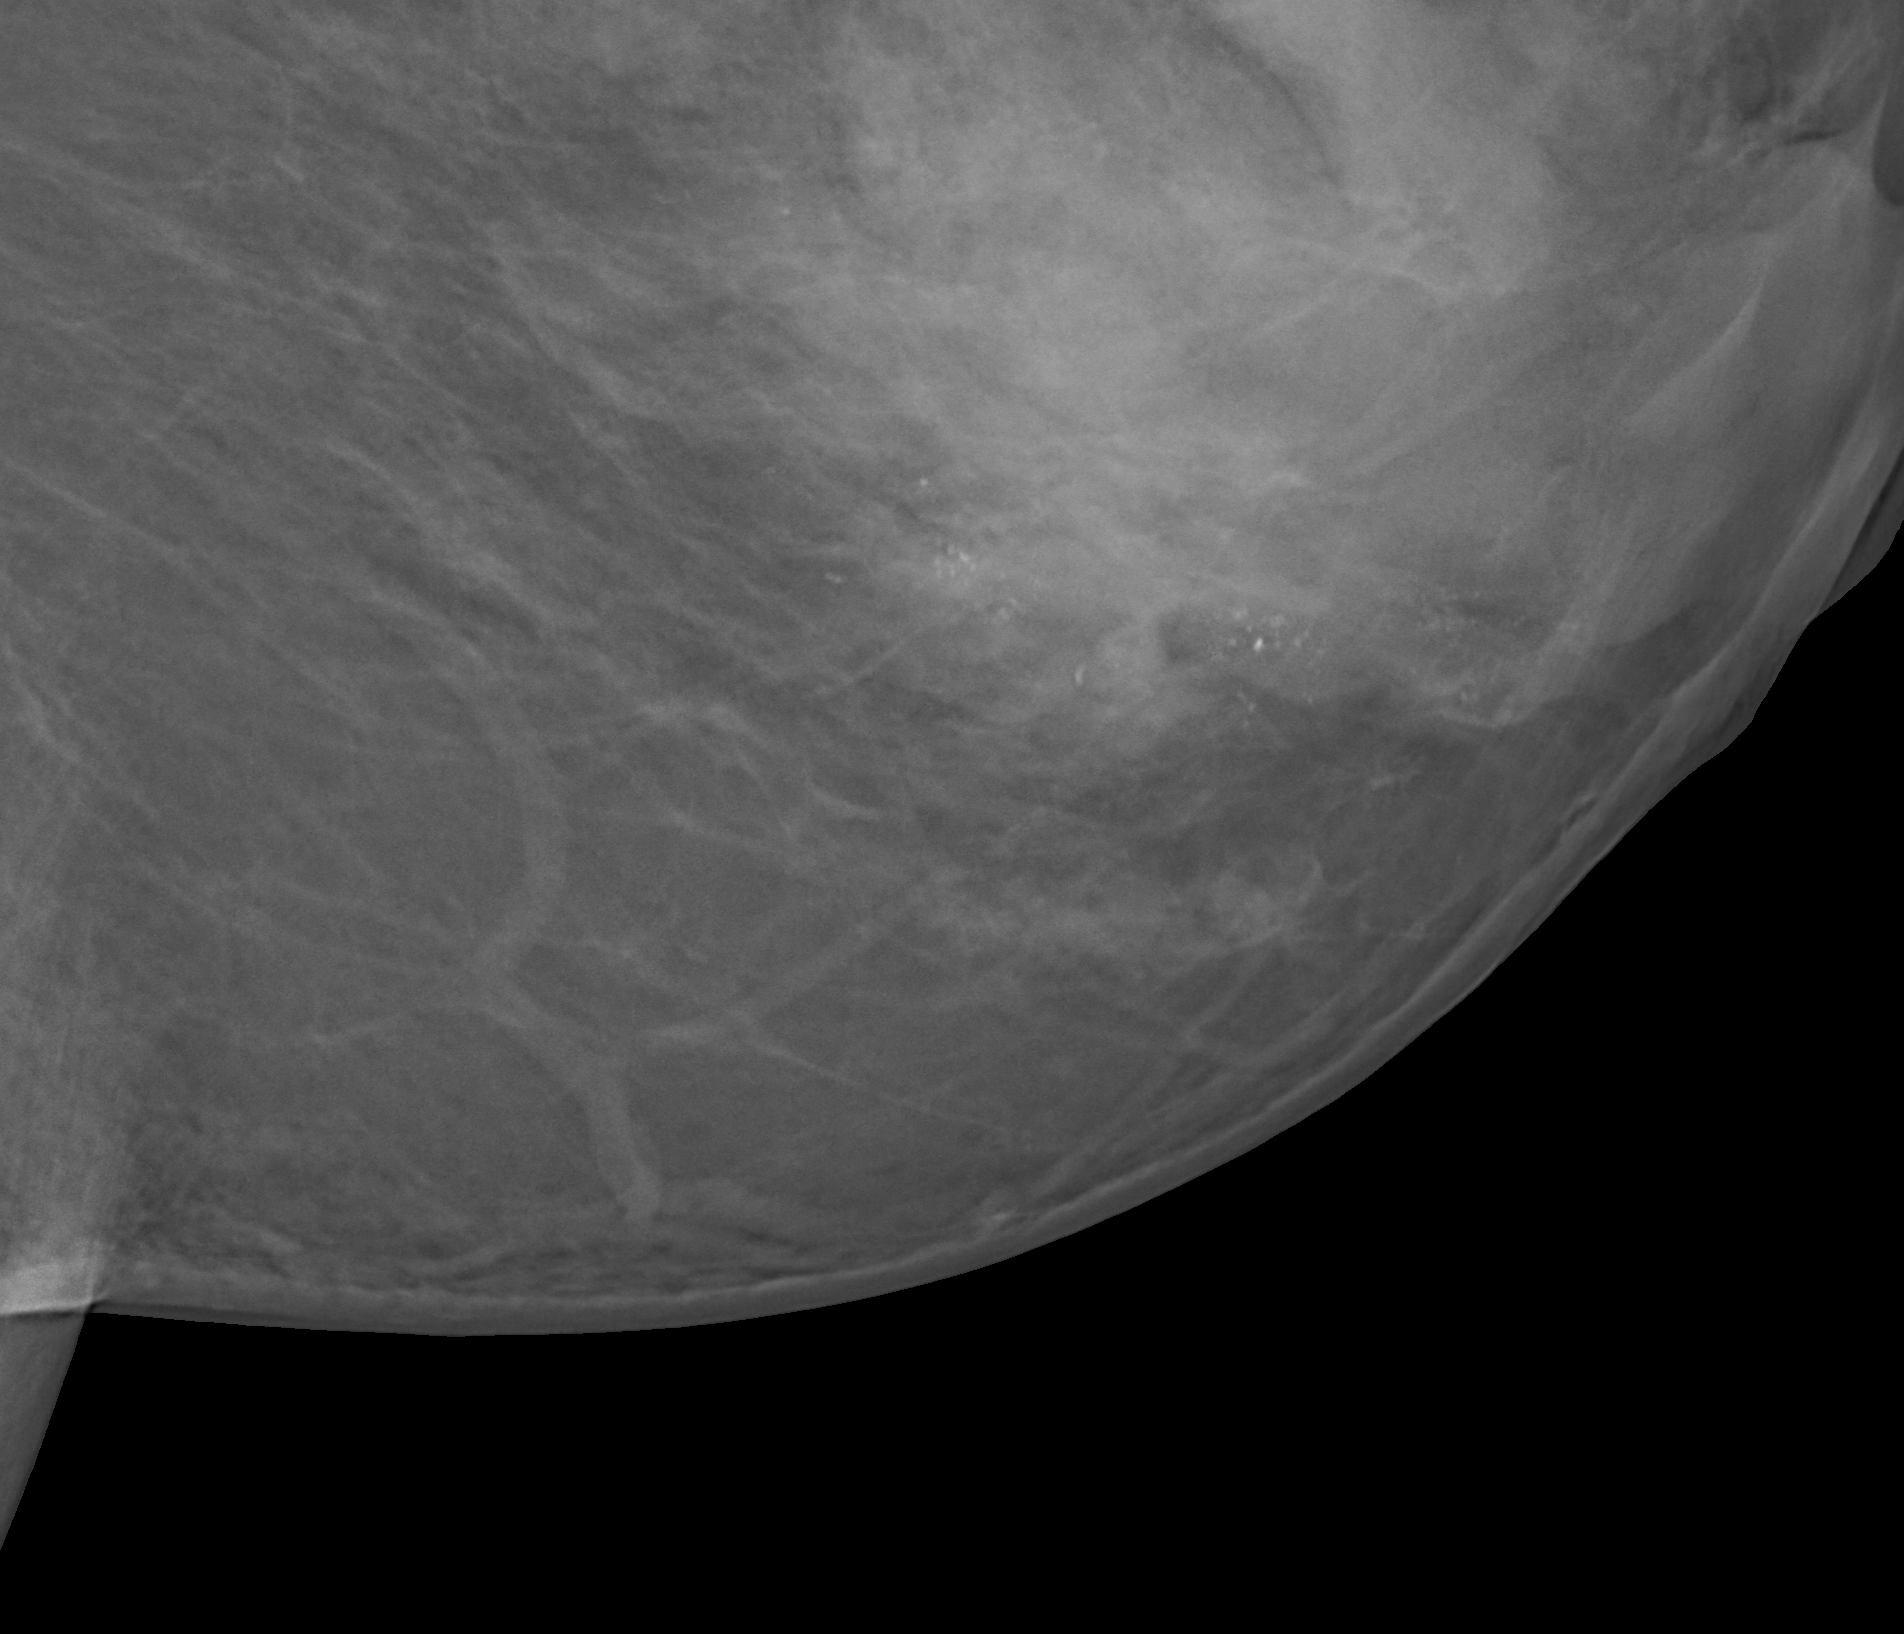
Close-up crop from a mammogram.
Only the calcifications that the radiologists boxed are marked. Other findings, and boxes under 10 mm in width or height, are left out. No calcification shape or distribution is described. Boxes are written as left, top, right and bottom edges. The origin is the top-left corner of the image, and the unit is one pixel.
Marked calcifications: {"left": 818, "top": 393, "right": 1423, "bottom": 807}